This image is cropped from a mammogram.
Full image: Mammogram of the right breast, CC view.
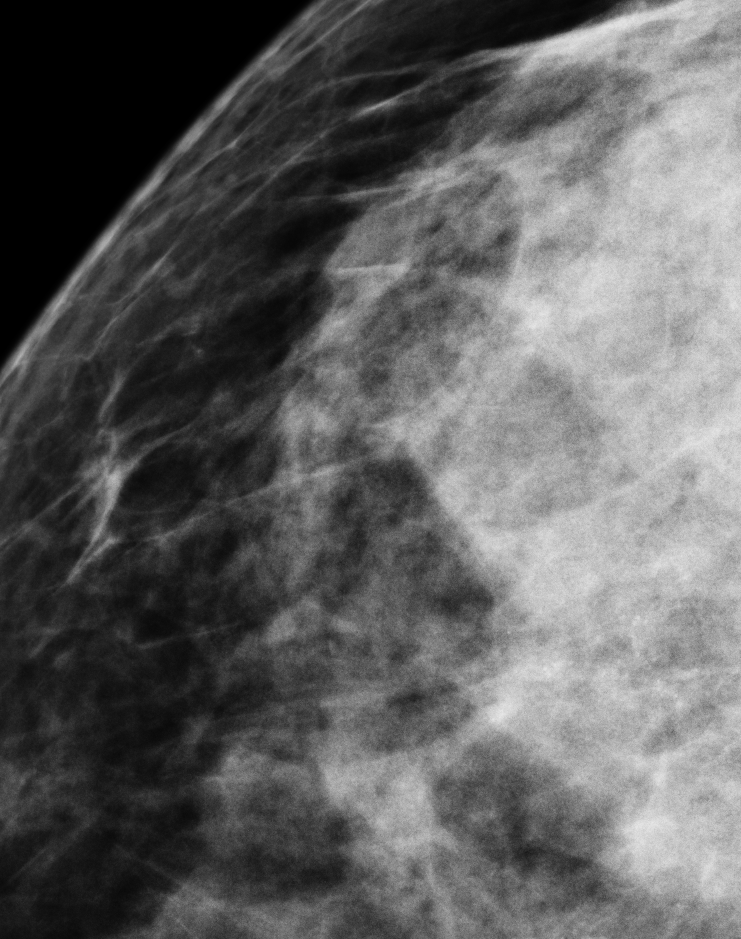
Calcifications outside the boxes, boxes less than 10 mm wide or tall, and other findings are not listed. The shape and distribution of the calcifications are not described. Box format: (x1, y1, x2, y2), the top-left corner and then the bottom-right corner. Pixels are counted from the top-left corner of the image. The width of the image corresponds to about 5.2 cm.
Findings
The radiologists marked microcalcifications: (539, 535, 703, 758).
The box measures about 11 x 16 mm (width x height).